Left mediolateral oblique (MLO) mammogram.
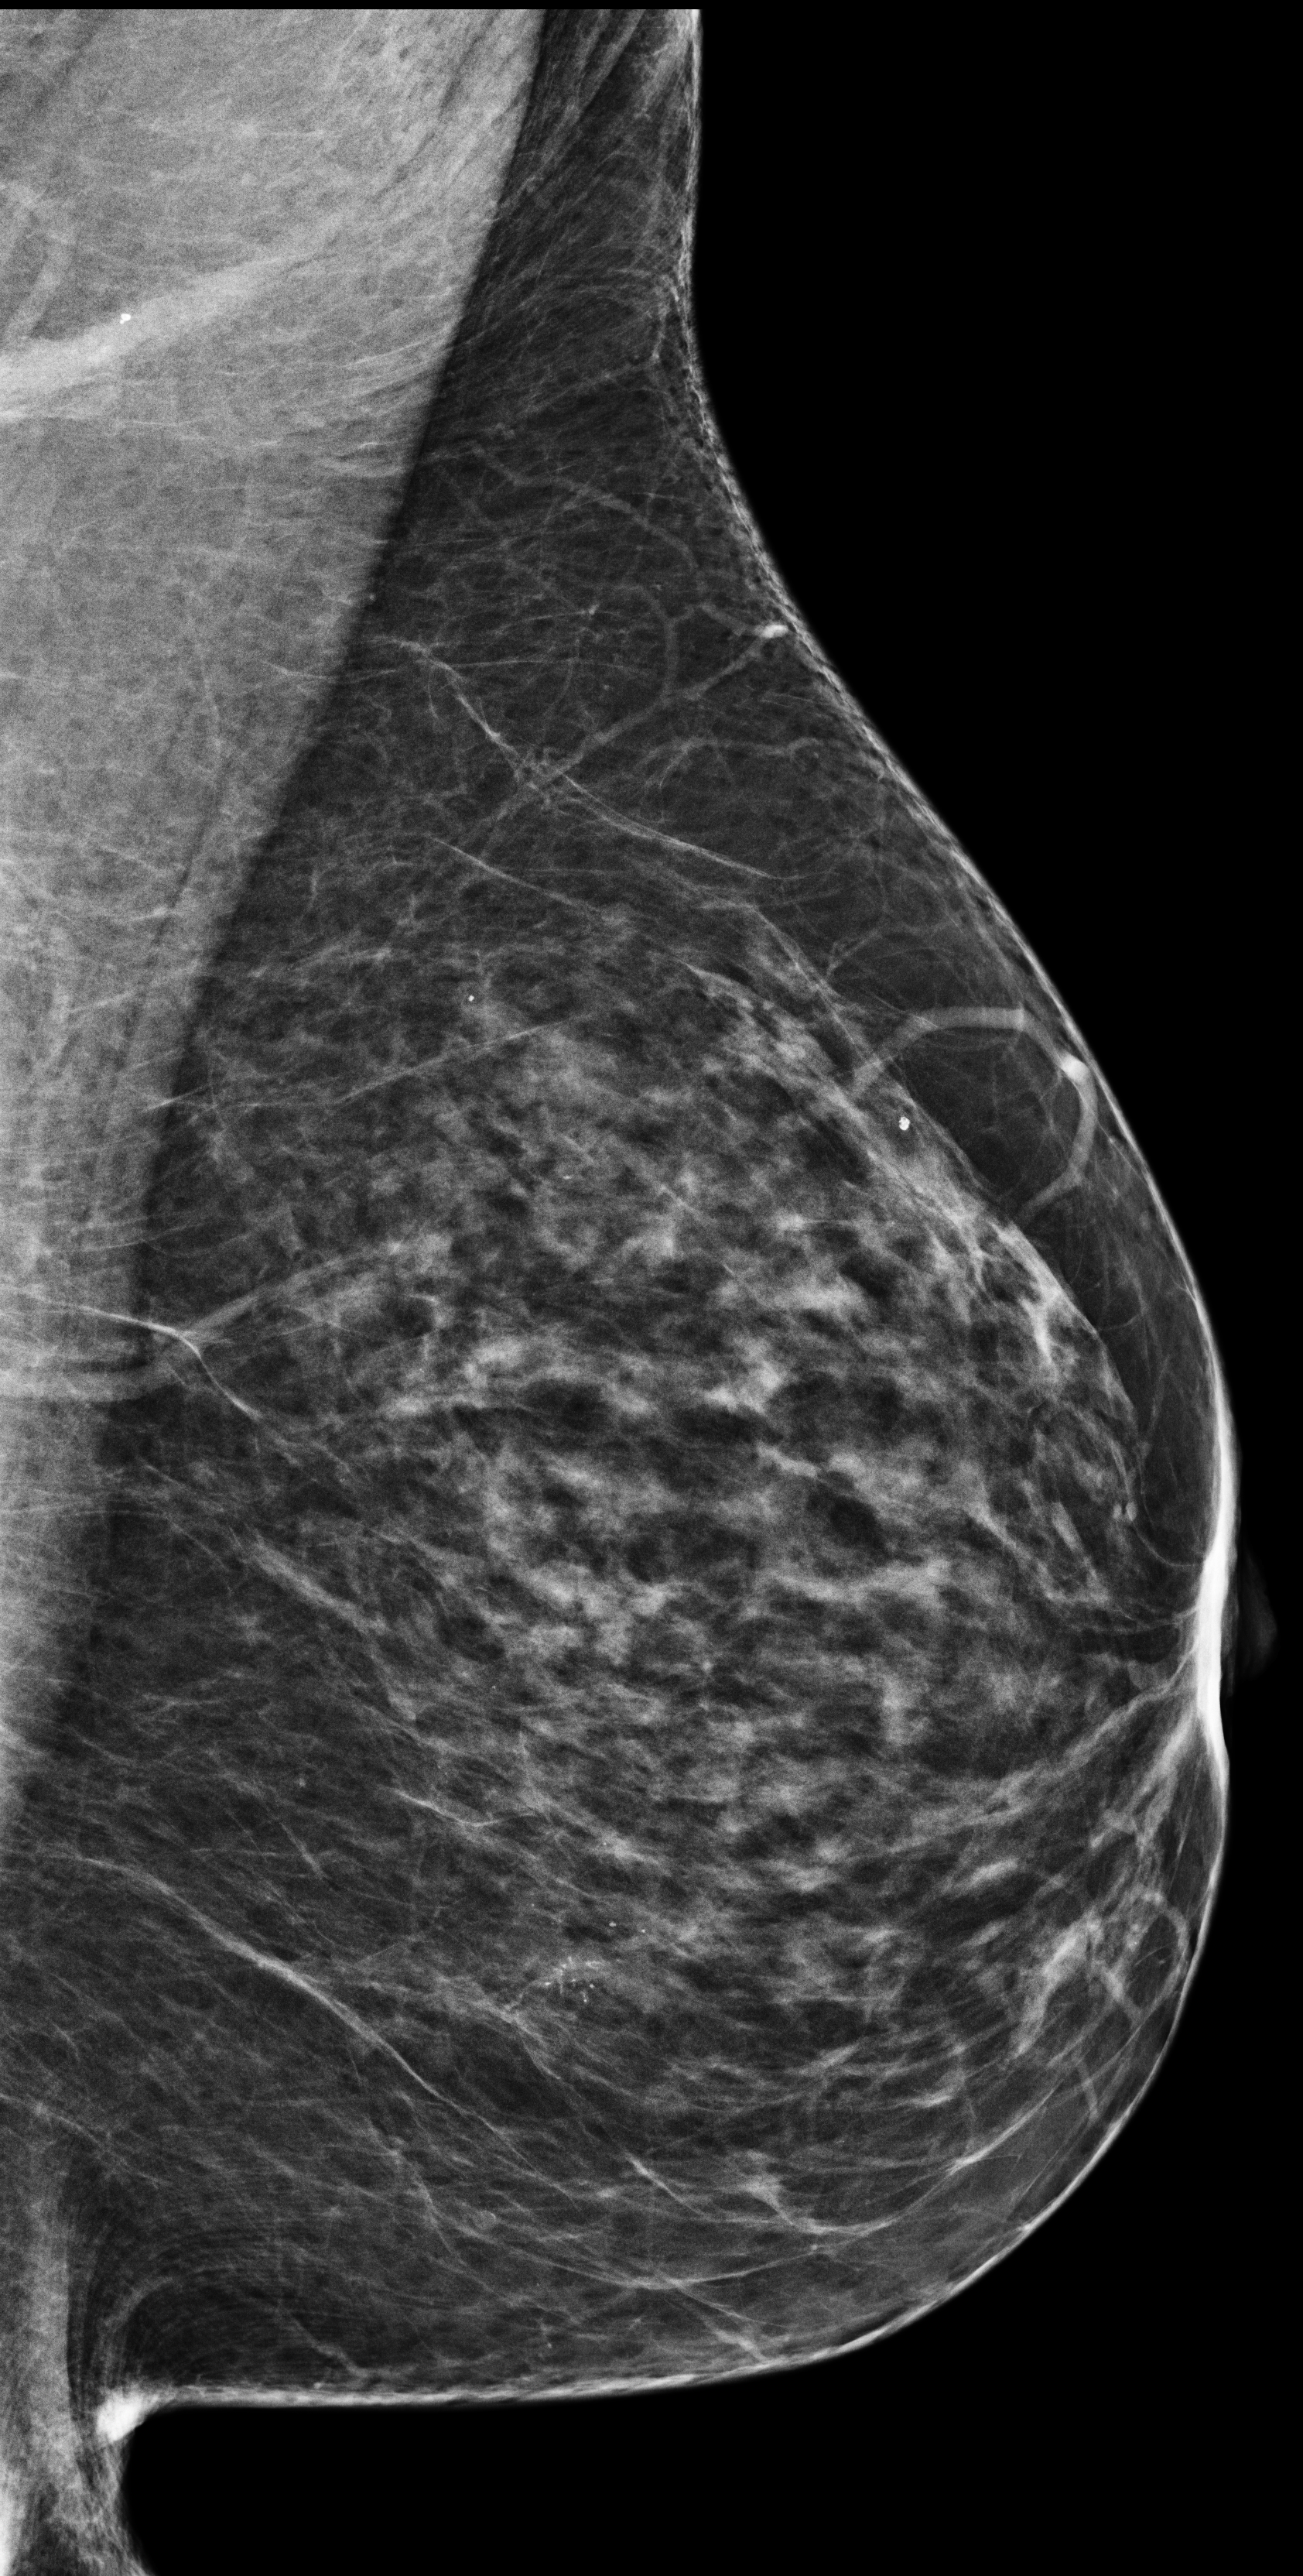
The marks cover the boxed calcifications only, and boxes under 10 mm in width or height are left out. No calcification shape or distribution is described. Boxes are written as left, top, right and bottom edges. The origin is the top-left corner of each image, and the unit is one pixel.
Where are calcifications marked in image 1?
In image 1, one box marks calcifications, at (left=513, top=1916, right=660, bottom=2029).
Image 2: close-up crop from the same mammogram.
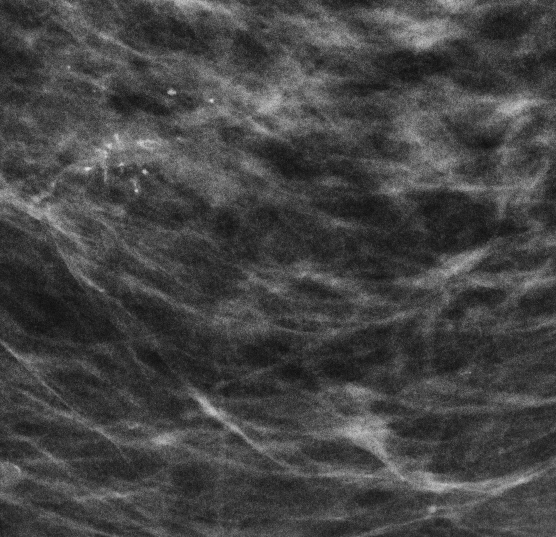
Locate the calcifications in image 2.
In image 2, the box around the marked calcifications lies at (left=43, top=81, right=233, bottom=227).